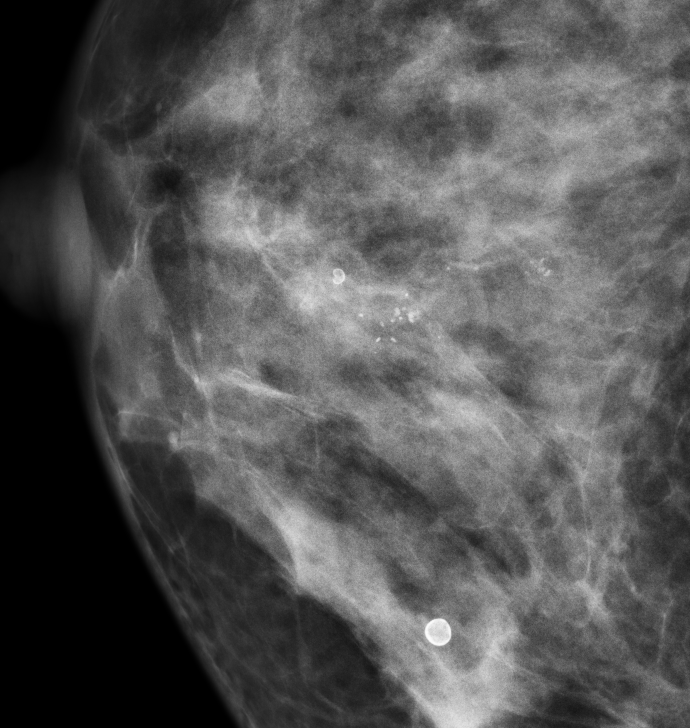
Part of a mammogram, cropped from the full view.
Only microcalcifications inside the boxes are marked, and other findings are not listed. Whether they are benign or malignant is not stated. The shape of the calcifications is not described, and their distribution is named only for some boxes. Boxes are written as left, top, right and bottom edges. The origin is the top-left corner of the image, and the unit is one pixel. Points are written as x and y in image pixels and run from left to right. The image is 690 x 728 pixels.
Marked microcalcifications: {"left": 347, "top": 249, "right": 564, "bottom": 360}
Number of individually marked calcifications: 17
Positions: {"x": 361, "y": 315}; {"x": 375, "y": 352}; {"x": 378, "y": 339}; {"x": 382, "y": 324}; {"x": 392, "y": 320}; {"x": 393, "y": 339}; {"x": 397, "y": 311}; {"x": 400, "y": 318}; {"x": 404, "y": 308}; {"x": 406, "y": 294}; {"x": 410, "y": 315}; {"x": 439, "y": 337}; {"x": 448, "y": 268}; {"x": 531, "y": 262}; {"x": 539, "y": 269}; {"x": 541, "y": 260}; {"x": 548, "y": 272}